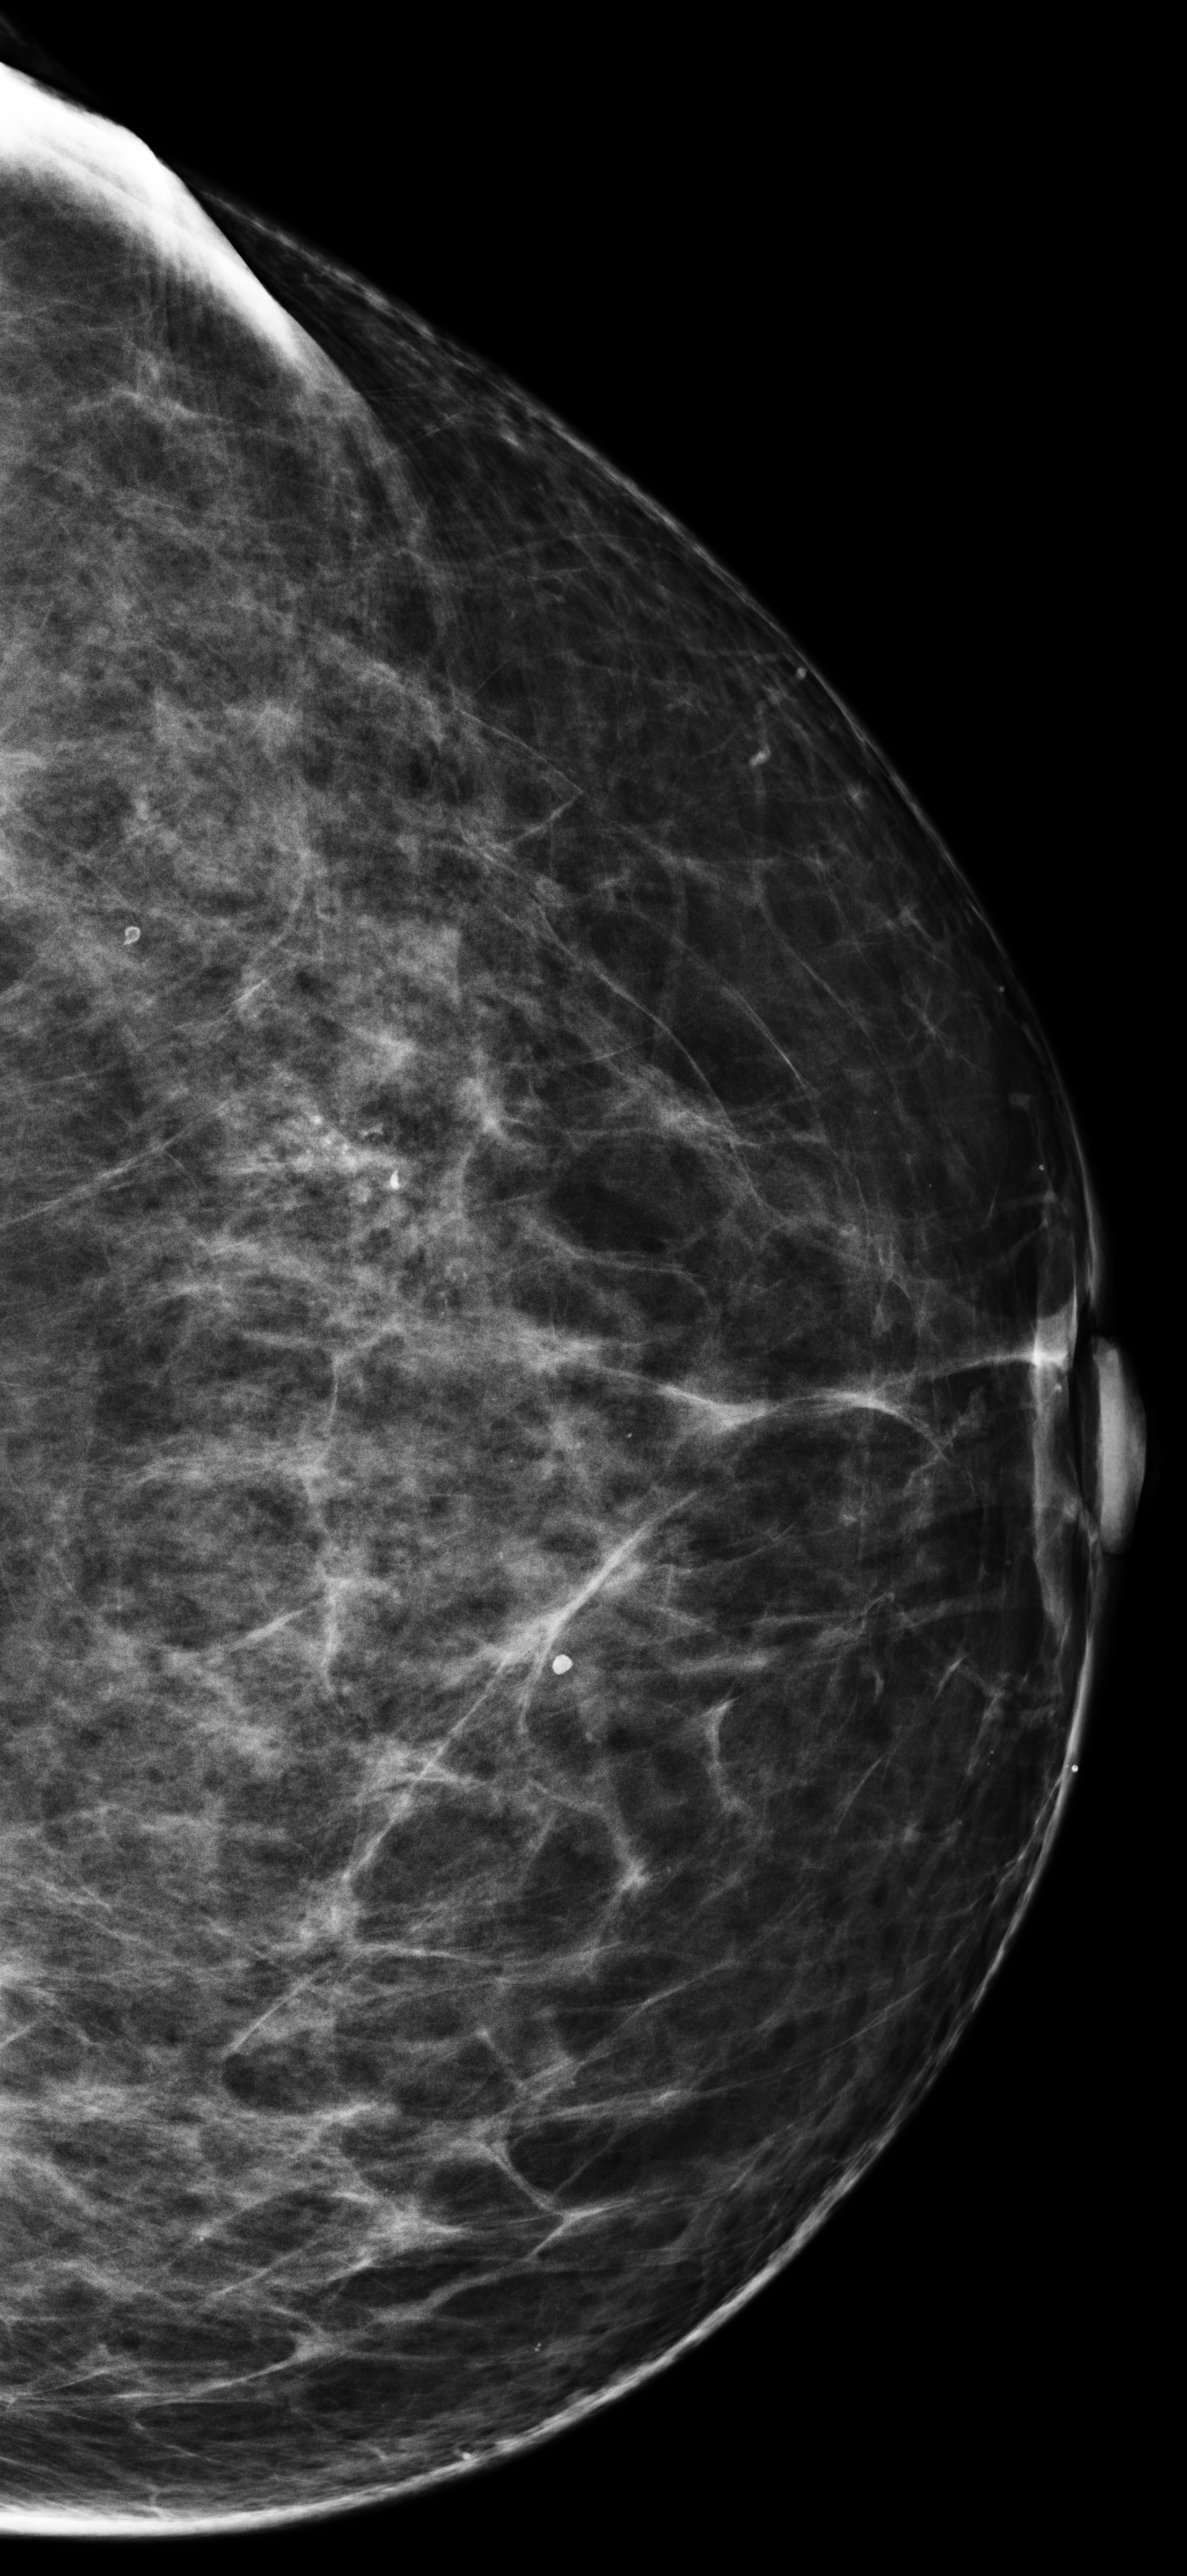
Craniocaudal (CC) view, left breast, digital mammogram.
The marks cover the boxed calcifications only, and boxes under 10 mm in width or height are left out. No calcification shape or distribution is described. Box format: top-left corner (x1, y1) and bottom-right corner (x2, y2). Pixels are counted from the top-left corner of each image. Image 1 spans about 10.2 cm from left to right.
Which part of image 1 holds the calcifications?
Marked in image 1: calcifications, at (x1=232, y1=1040, x2=436, y2=1231) and (x1=447, y1=1322, x2=622, y2=1504).
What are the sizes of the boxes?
Size of the boxes: about 18 x 16 mm and 15 x 16 mm (width x height).
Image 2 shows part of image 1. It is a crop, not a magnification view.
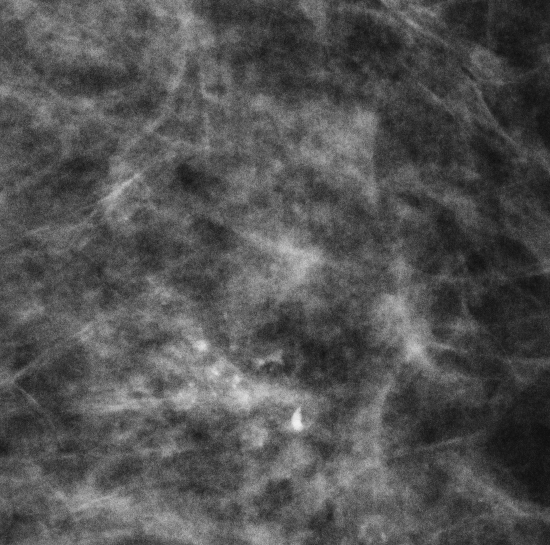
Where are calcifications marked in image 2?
In image 2, the box around the marked calcifications lies at (x1=98, y1=248, x2=348, y2=482).
Image 2 contains the first of the boxes listed for image 1.
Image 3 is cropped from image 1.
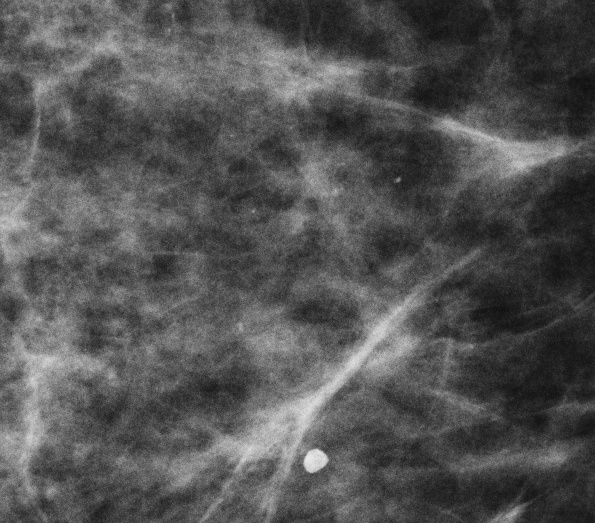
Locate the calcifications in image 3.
In image 3, the box around the marked calcifications lies at (x1=174, y1=41, x2=389, y2=264).
Image 3 contains the second of the boxes listed for image 1.